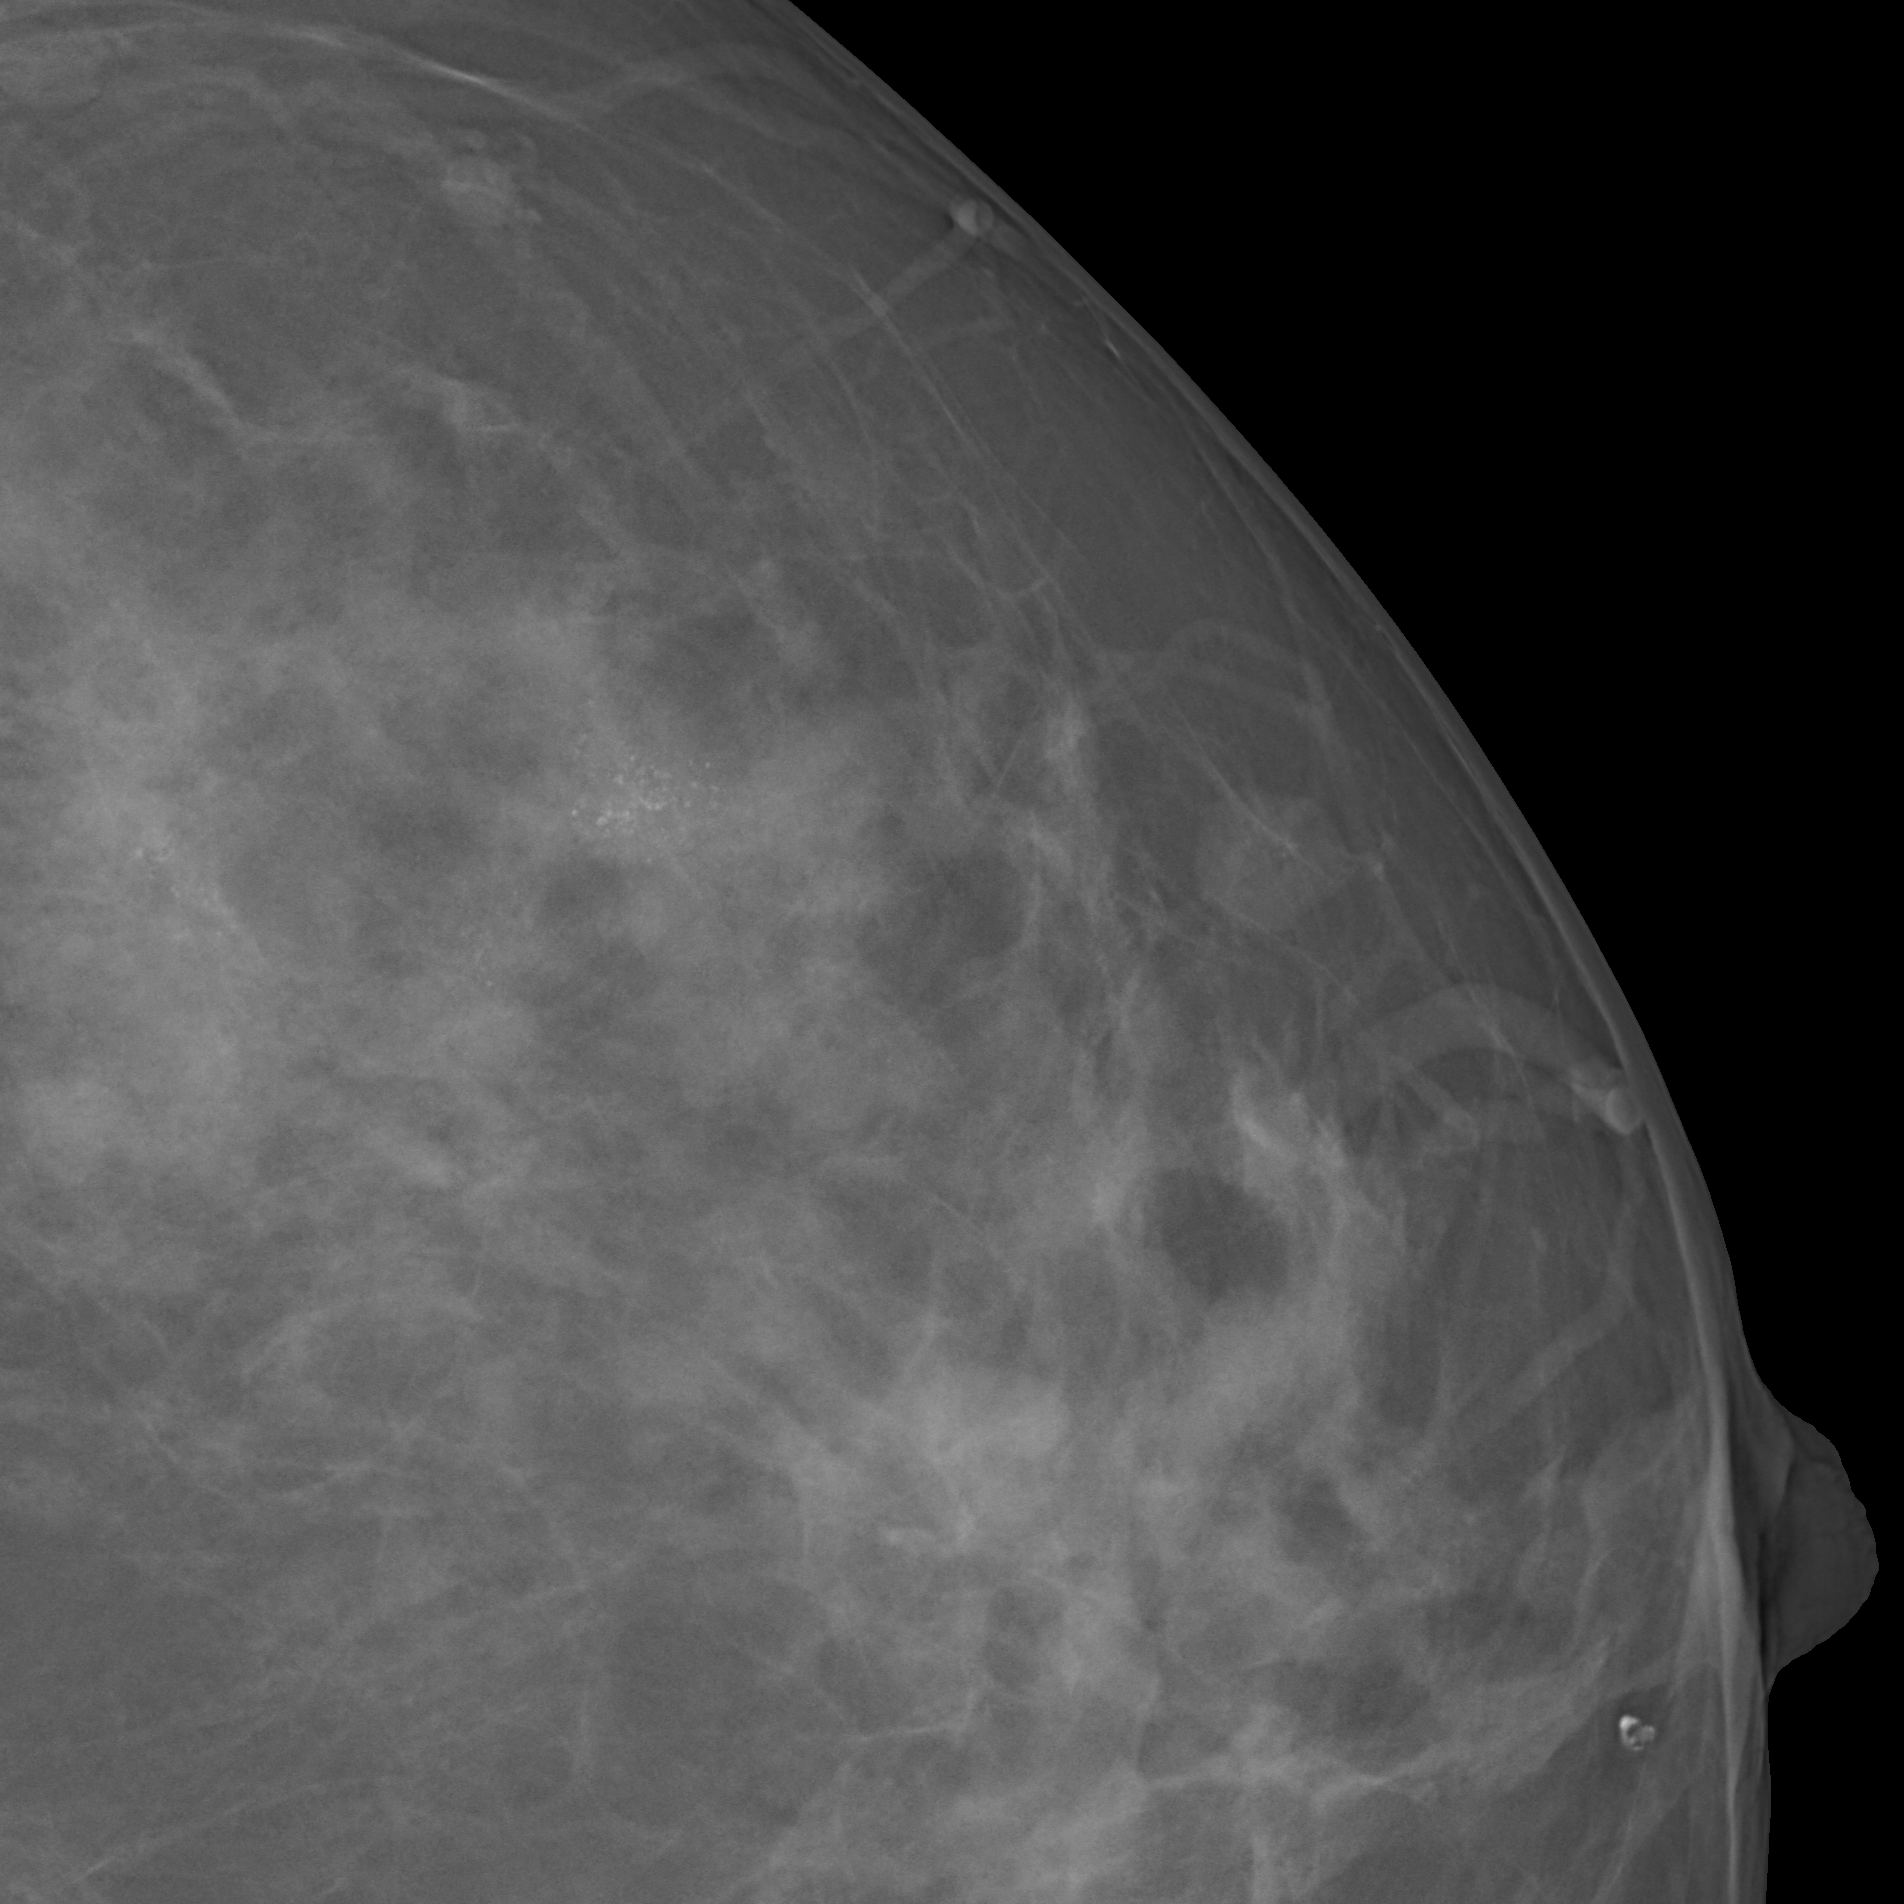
This image is cropped from a mammogram.
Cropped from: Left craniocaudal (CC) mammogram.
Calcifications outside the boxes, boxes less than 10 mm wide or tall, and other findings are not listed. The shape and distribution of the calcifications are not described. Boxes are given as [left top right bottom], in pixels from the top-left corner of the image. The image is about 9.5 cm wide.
Marked calcifications: [141 742 796 1037]
Box size (width x height): about 33 x 15 mm